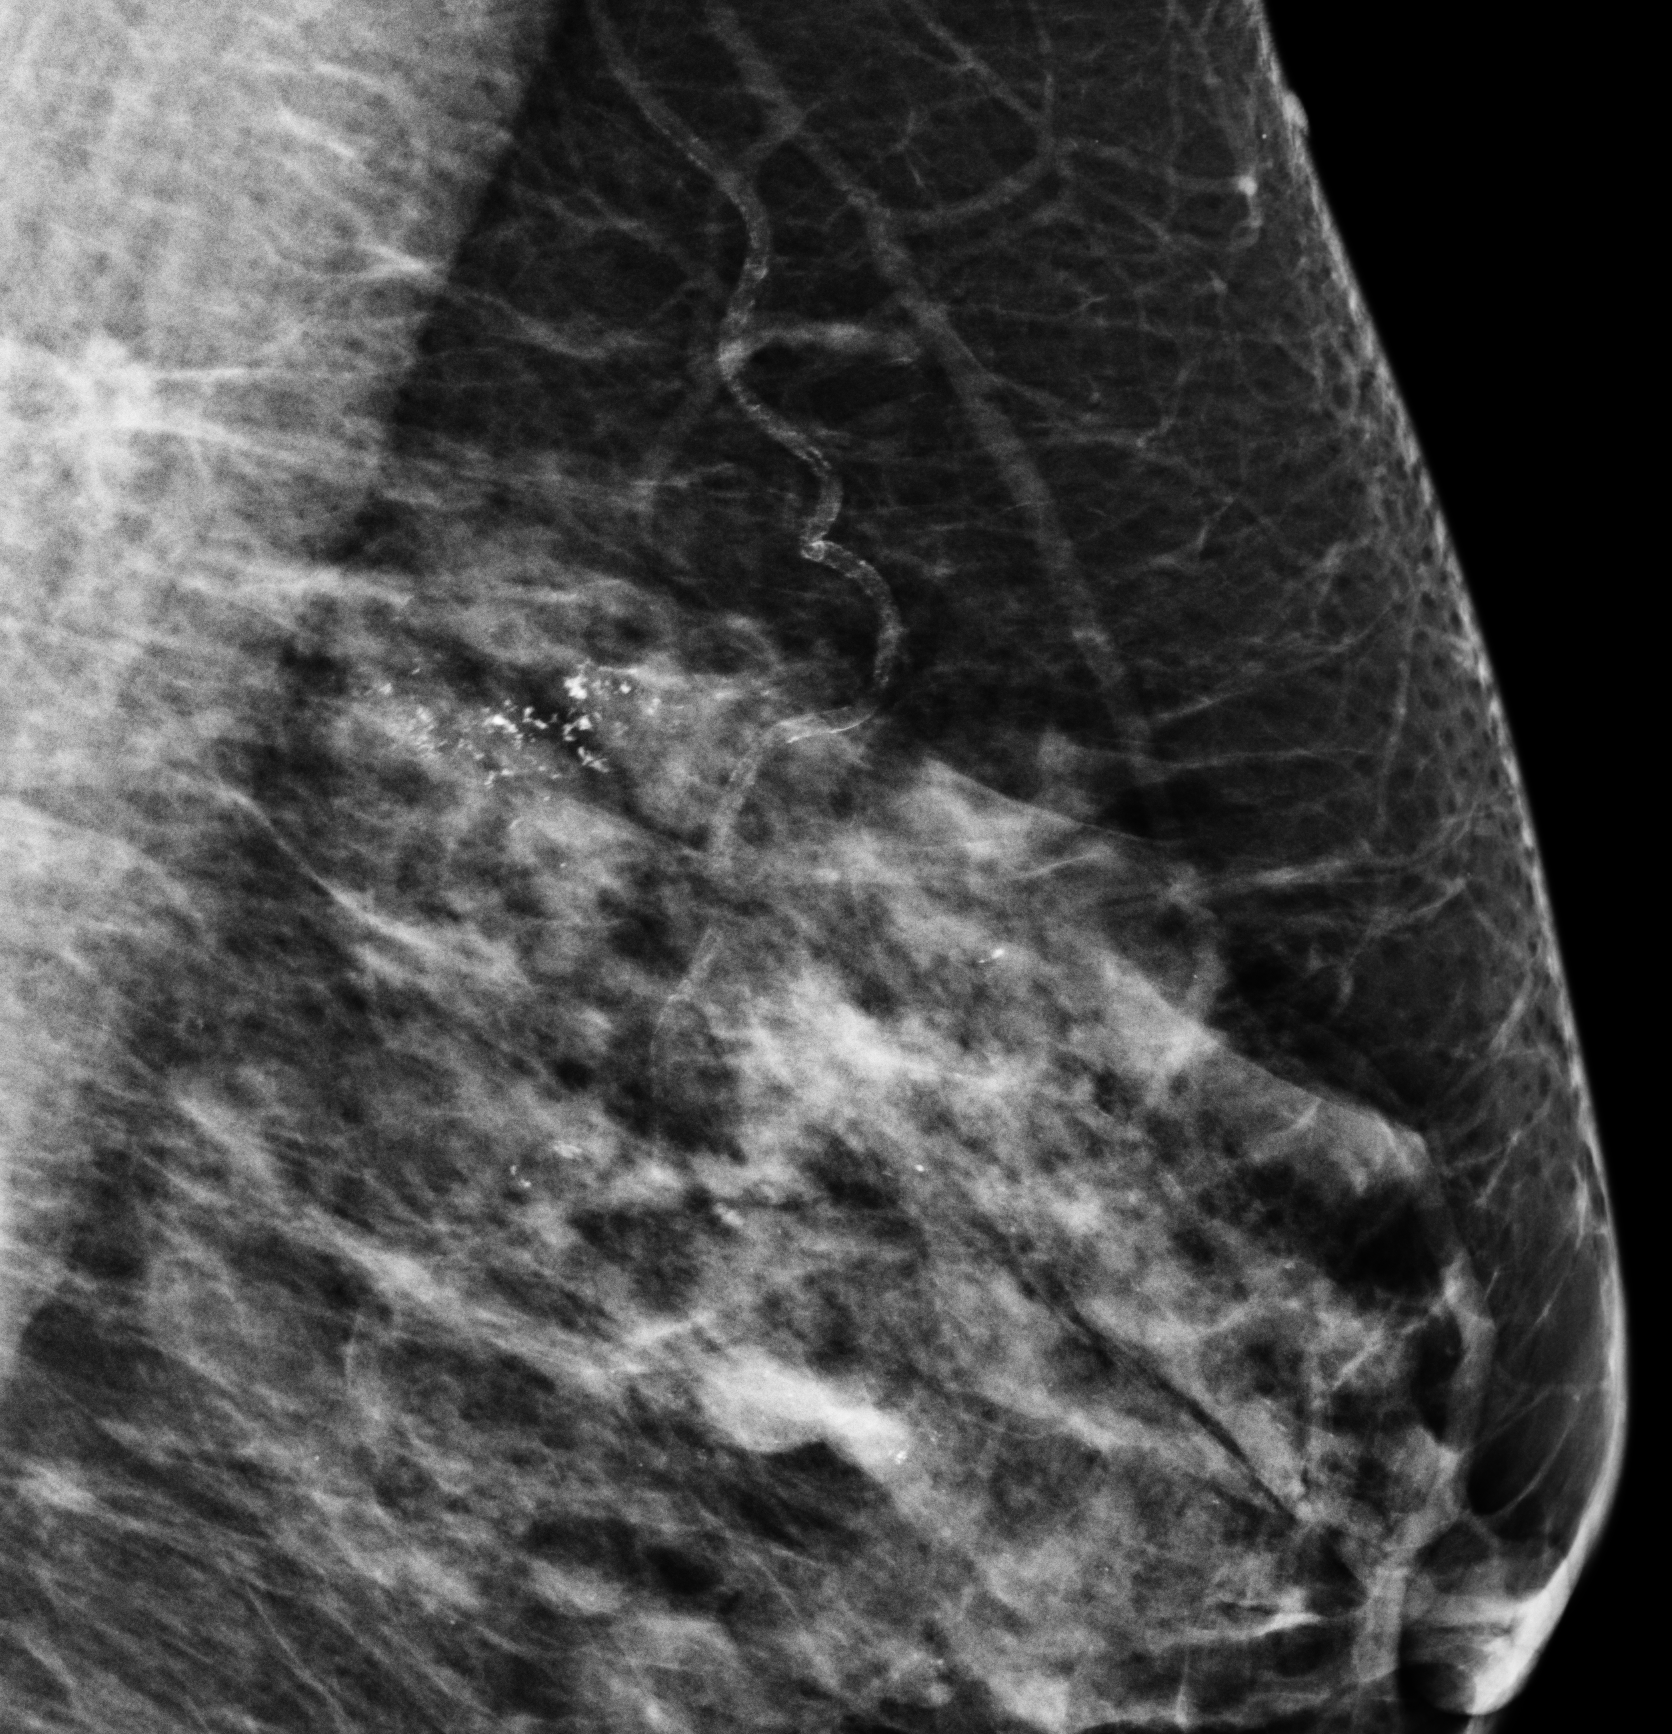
Close-up crop from a mammogram.
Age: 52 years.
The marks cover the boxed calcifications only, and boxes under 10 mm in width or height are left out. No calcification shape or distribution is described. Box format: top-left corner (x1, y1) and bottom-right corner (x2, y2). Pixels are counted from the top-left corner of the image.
Marked: calcifications, at (x1=344, y1=614, x2=771, y2=840).